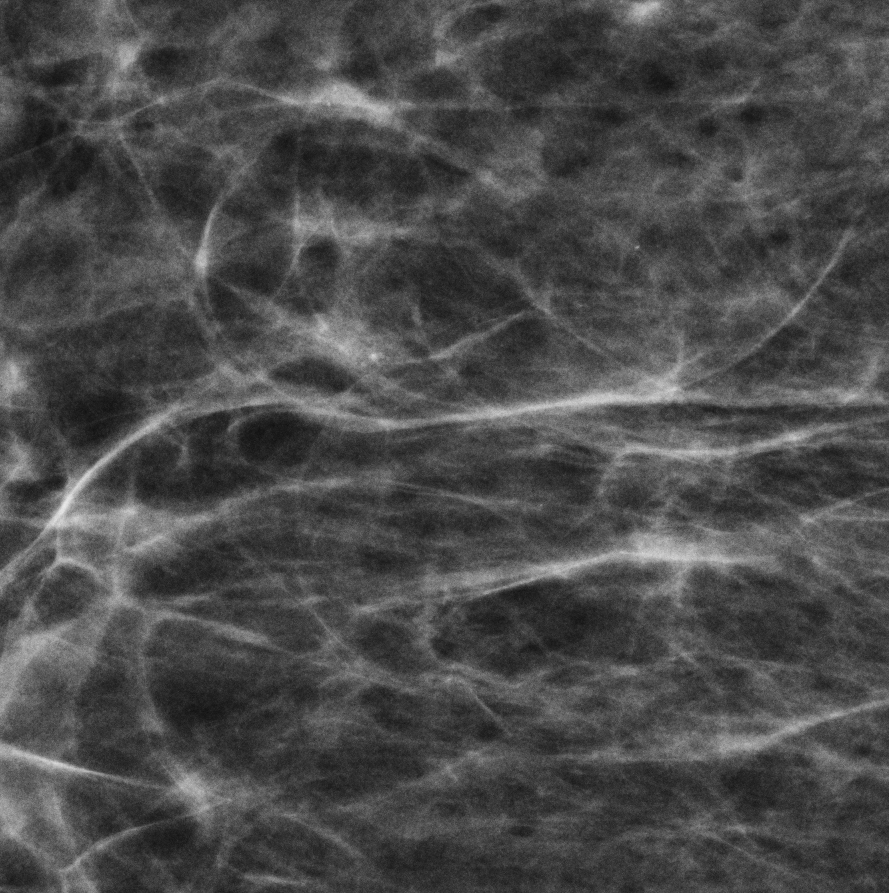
Part of a mammogram, cropped from the full view.
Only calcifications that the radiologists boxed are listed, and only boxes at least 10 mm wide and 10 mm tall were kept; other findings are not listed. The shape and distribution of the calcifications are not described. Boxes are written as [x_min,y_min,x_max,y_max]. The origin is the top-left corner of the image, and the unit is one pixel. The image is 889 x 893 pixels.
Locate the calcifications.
In the image, one box marks calcifications, at [286,258,452,444].